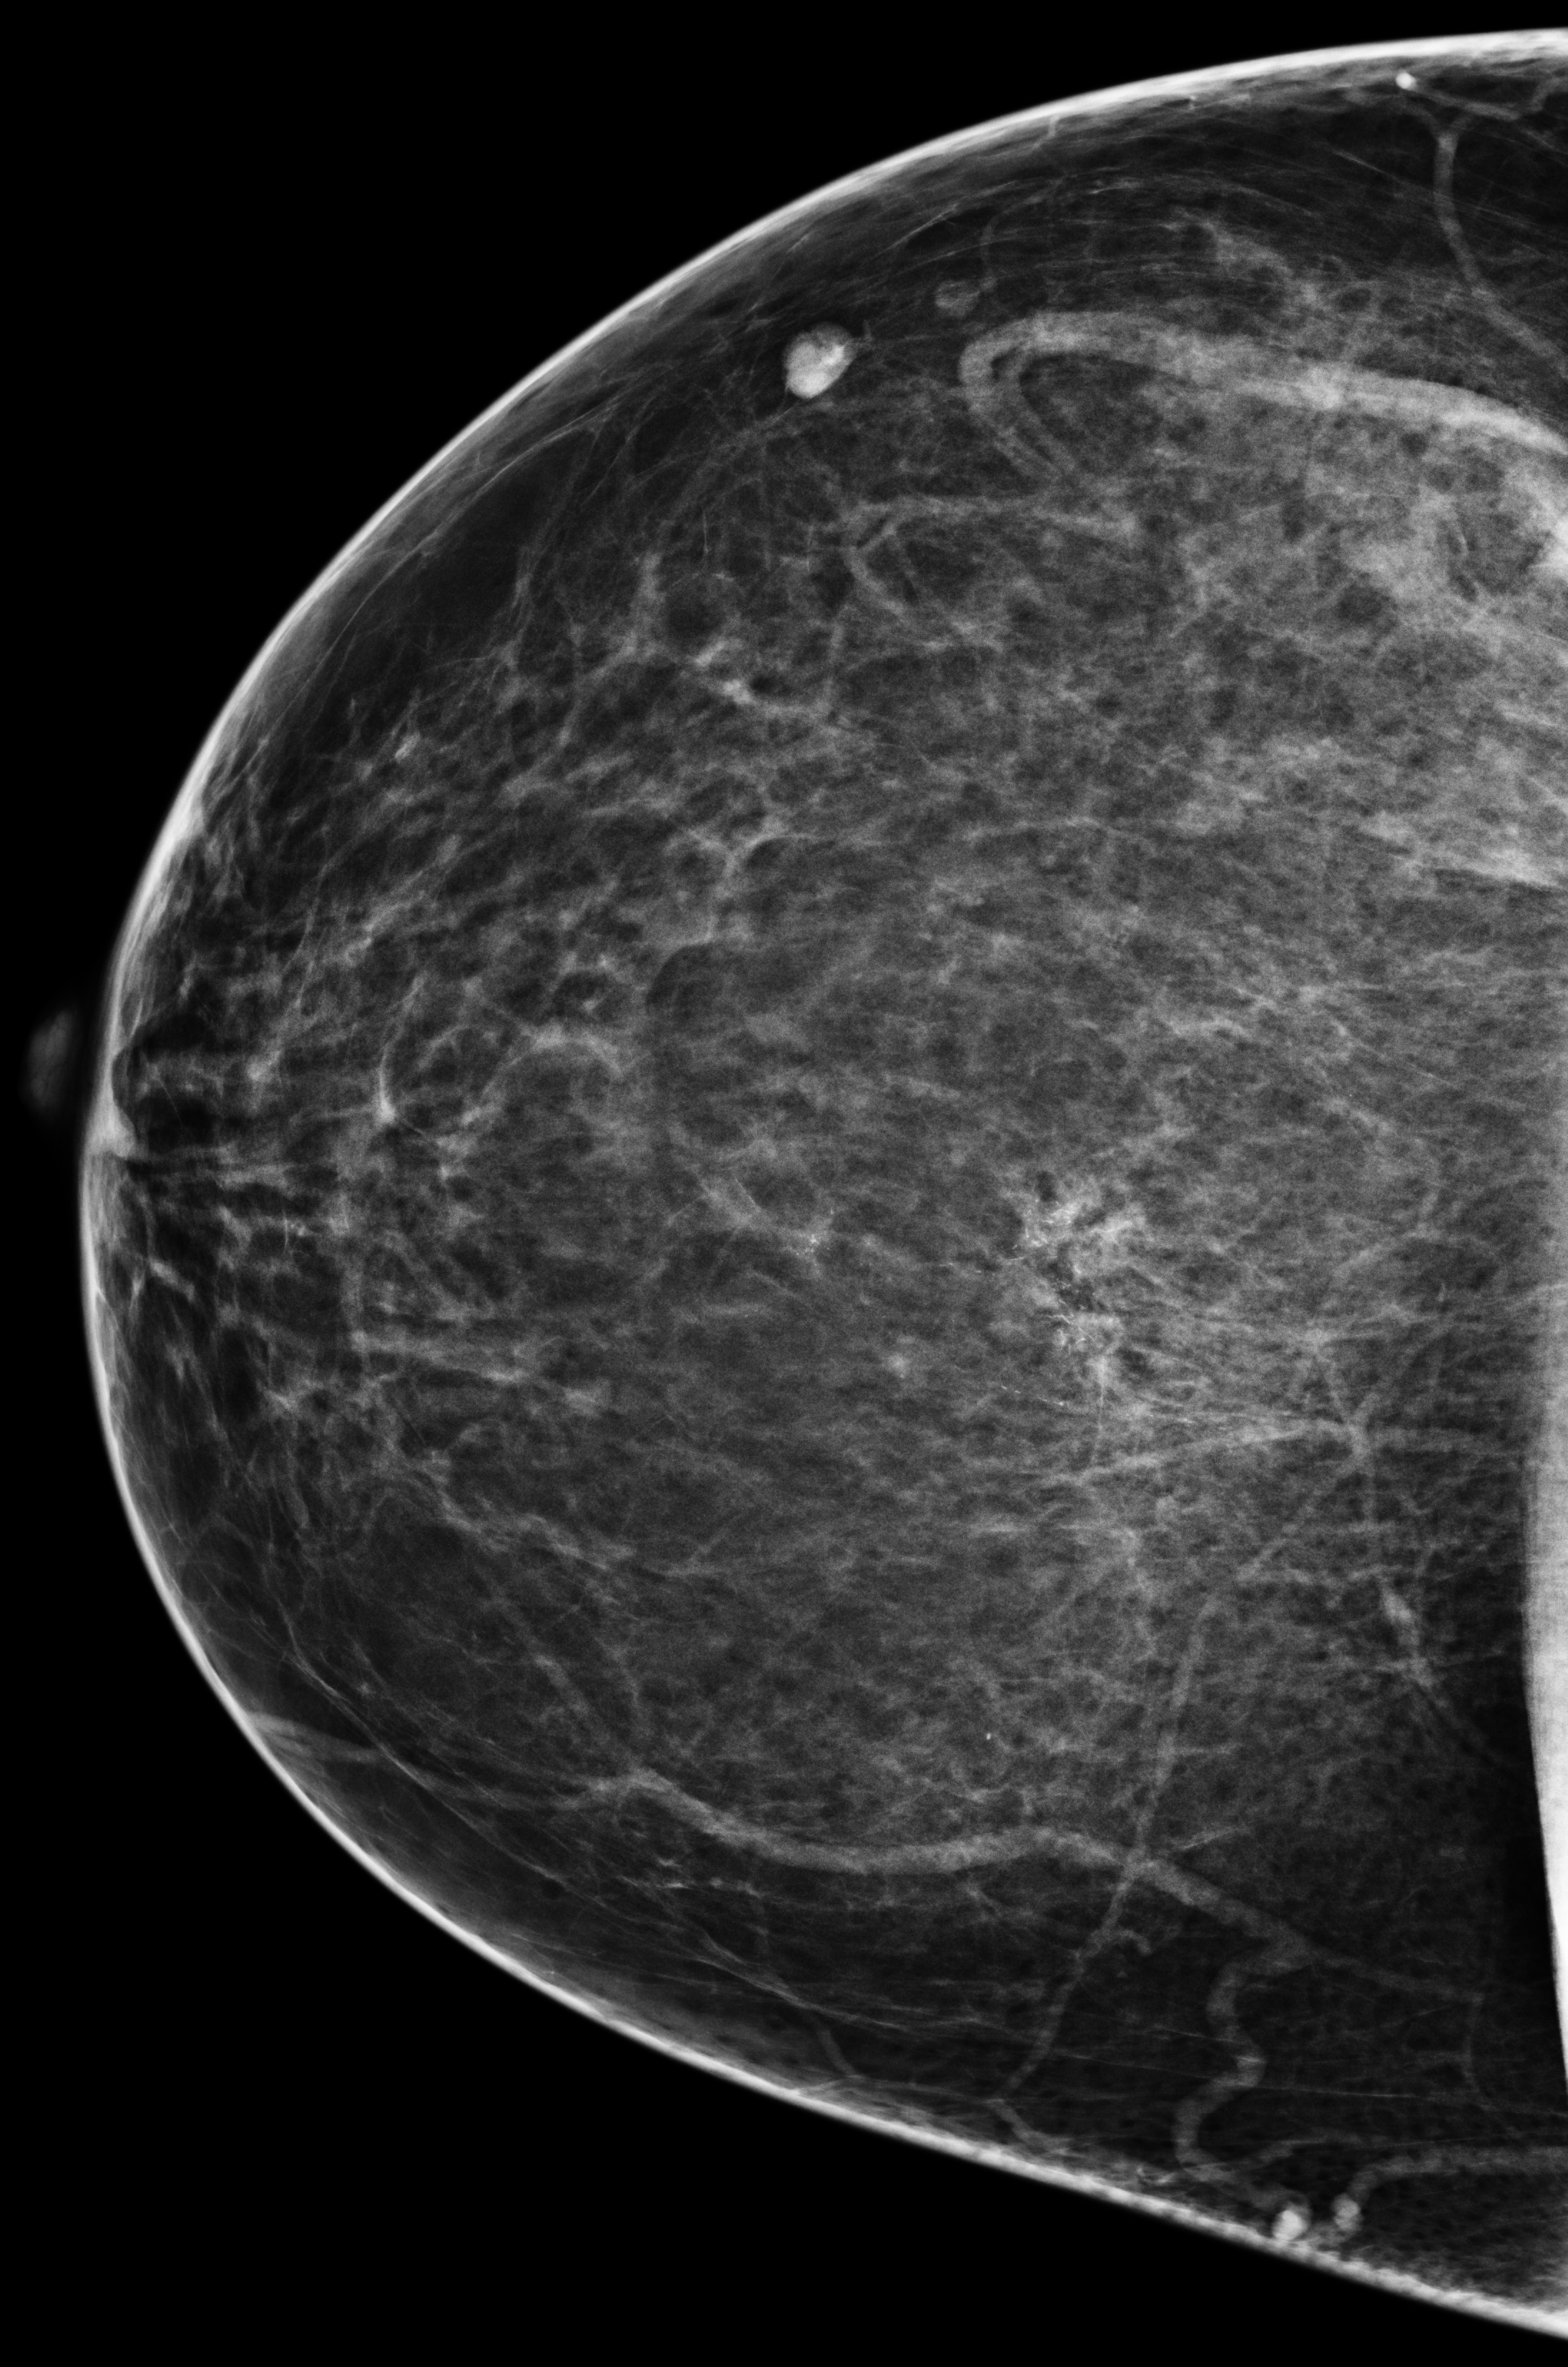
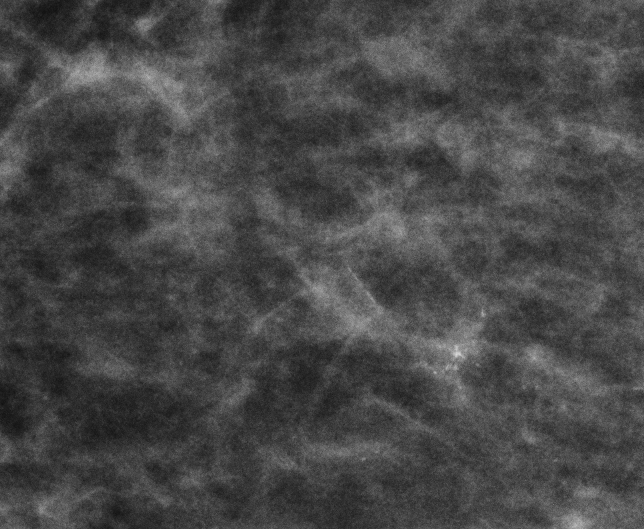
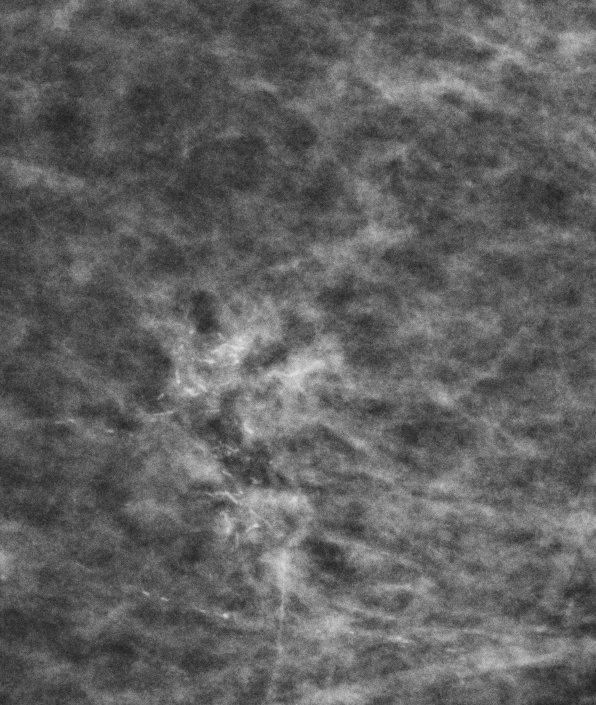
Right CC mammogram.
Mammography unit: Hologic.
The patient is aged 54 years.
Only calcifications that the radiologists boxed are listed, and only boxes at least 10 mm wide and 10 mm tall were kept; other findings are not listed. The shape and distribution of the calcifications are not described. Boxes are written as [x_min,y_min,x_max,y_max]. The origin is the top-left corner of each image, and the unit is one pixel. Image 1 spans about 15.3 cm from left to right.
In image 1, two boxes mark microcalcifications, at [763,1203,896,1314] and [986,1185,1147,1439].
Size of the boxes: about 13 x 11 mm and 16 x 25 mm (width x height).
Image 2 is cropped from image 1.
Within this crop (image 2) the box around the marked calcifications lies at [386,301,572,456].
Image 2 contains the first of the boxes listed for image 1.
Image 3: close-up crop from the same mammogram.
In image 3, the box around the marked calcifications lies at [120,310,345,665].
Image 3 contains the second of the boxes listed for image 1.